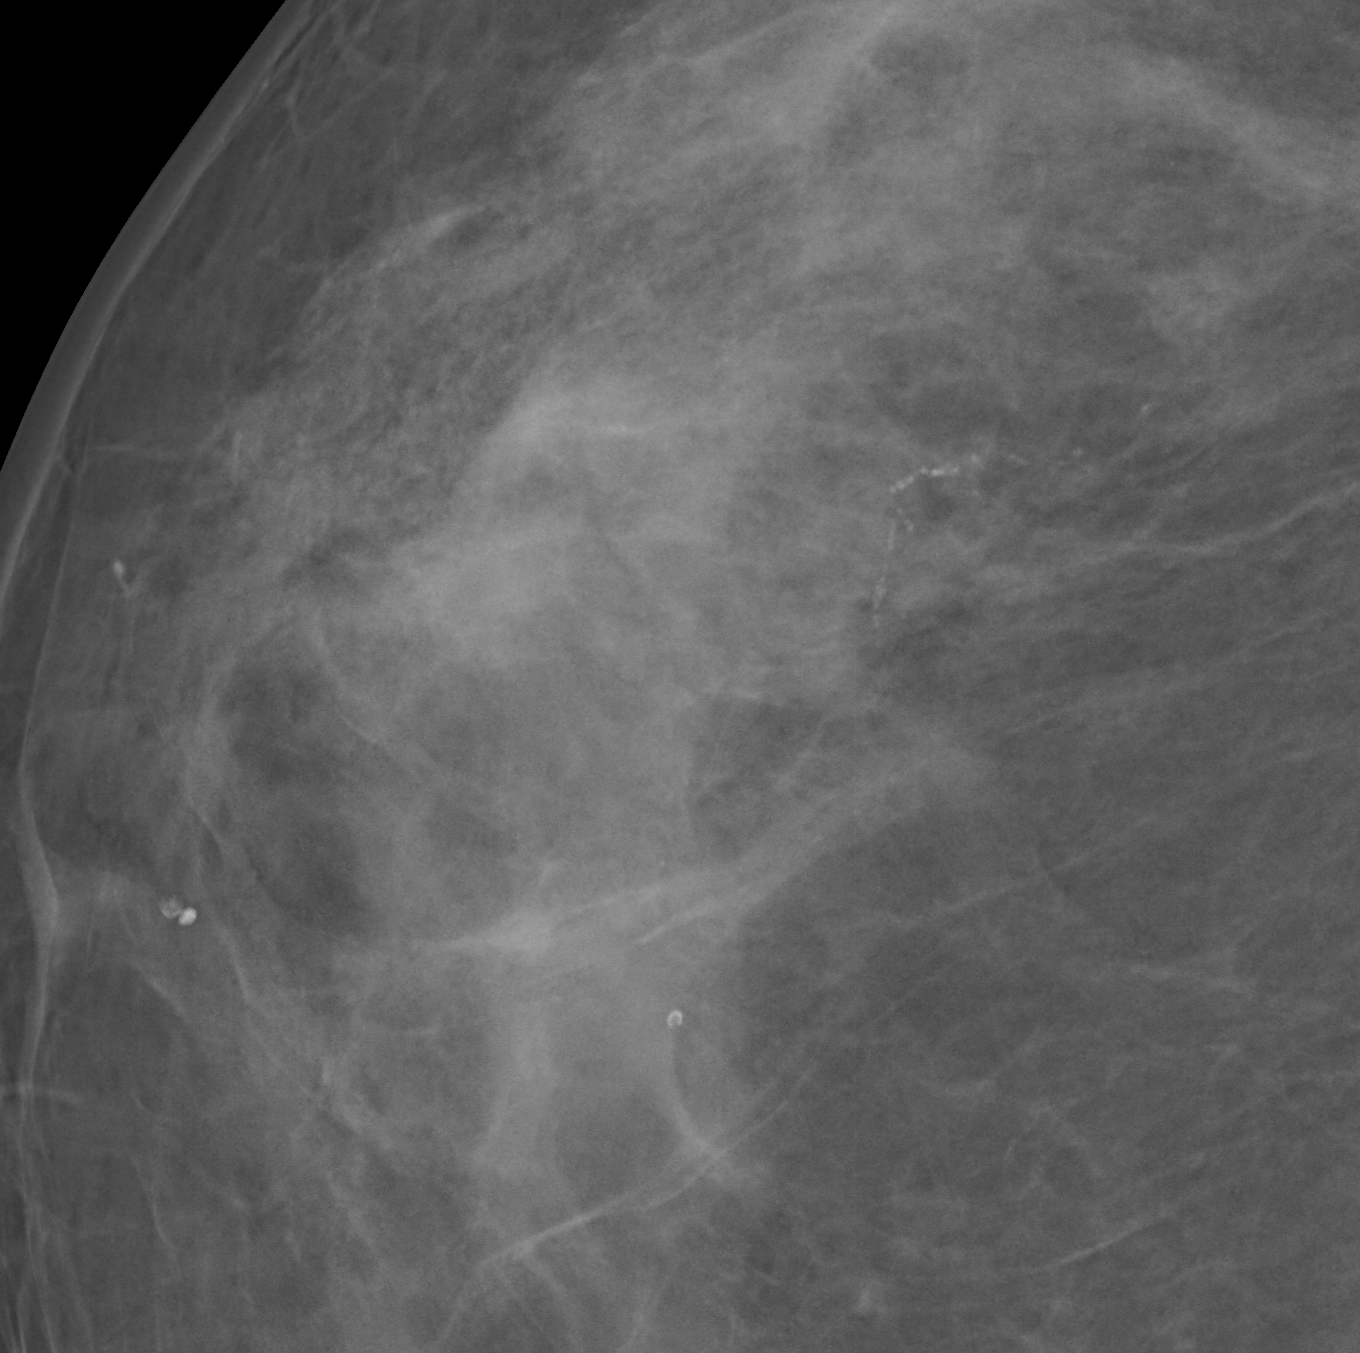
This image is cropped from a mammogram.
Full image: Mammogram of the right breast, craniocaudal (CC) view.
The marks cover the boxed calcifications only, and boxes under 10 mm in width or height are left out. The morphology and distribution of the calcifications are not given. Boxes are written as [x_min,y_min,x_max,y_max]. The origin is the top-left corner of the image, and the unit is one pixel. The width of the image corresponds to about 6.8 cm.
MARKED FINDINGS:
The radiologists marked microcalcifications: [858,377,1180,660].
The box measures about 16 x 14 mm (width x height).